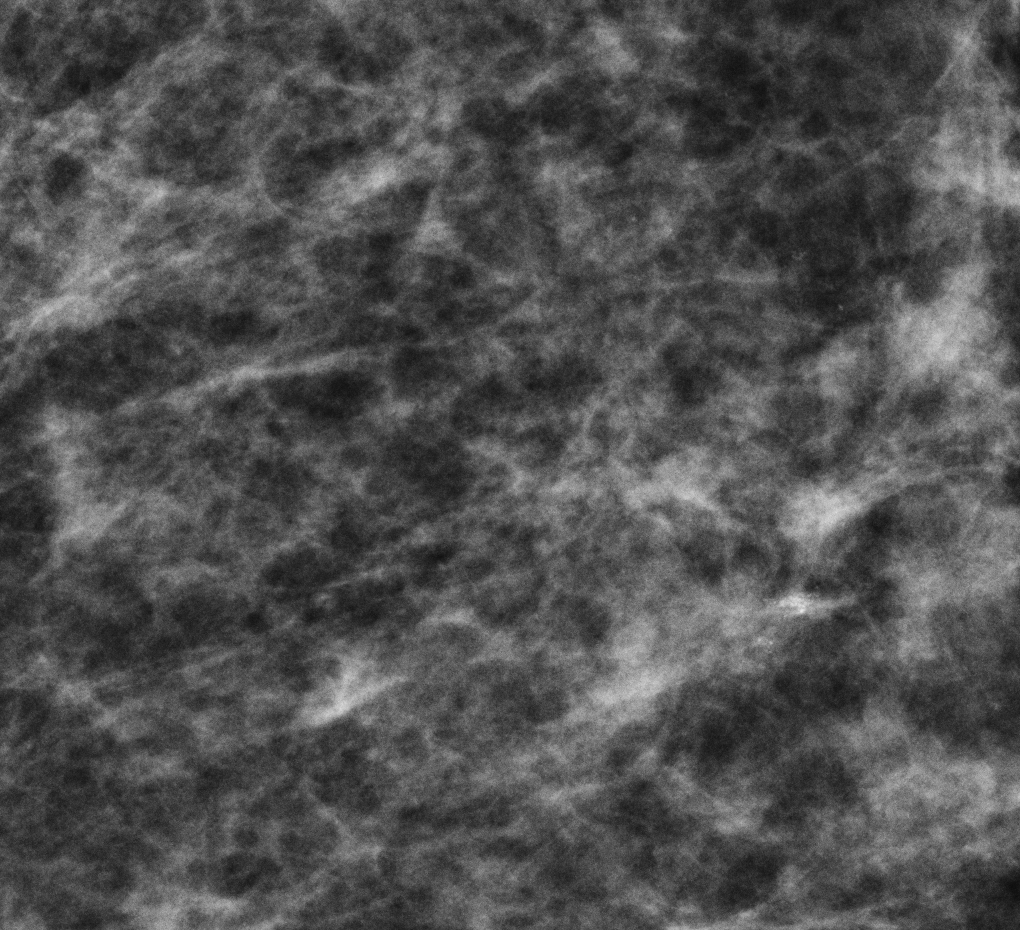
Close-up crop from a mammogram.
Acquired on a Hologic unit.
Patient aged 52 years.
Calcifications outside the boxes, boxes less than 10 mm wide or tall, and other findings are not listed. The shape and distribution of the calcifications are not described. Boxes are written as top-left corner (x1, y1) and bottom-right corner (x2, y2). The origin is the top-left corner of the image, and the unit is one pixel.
{"finding": "microcalcifications", "boxes": [{"x1": 675, "y1": 457, "x2": 955, "y2": 717}]}